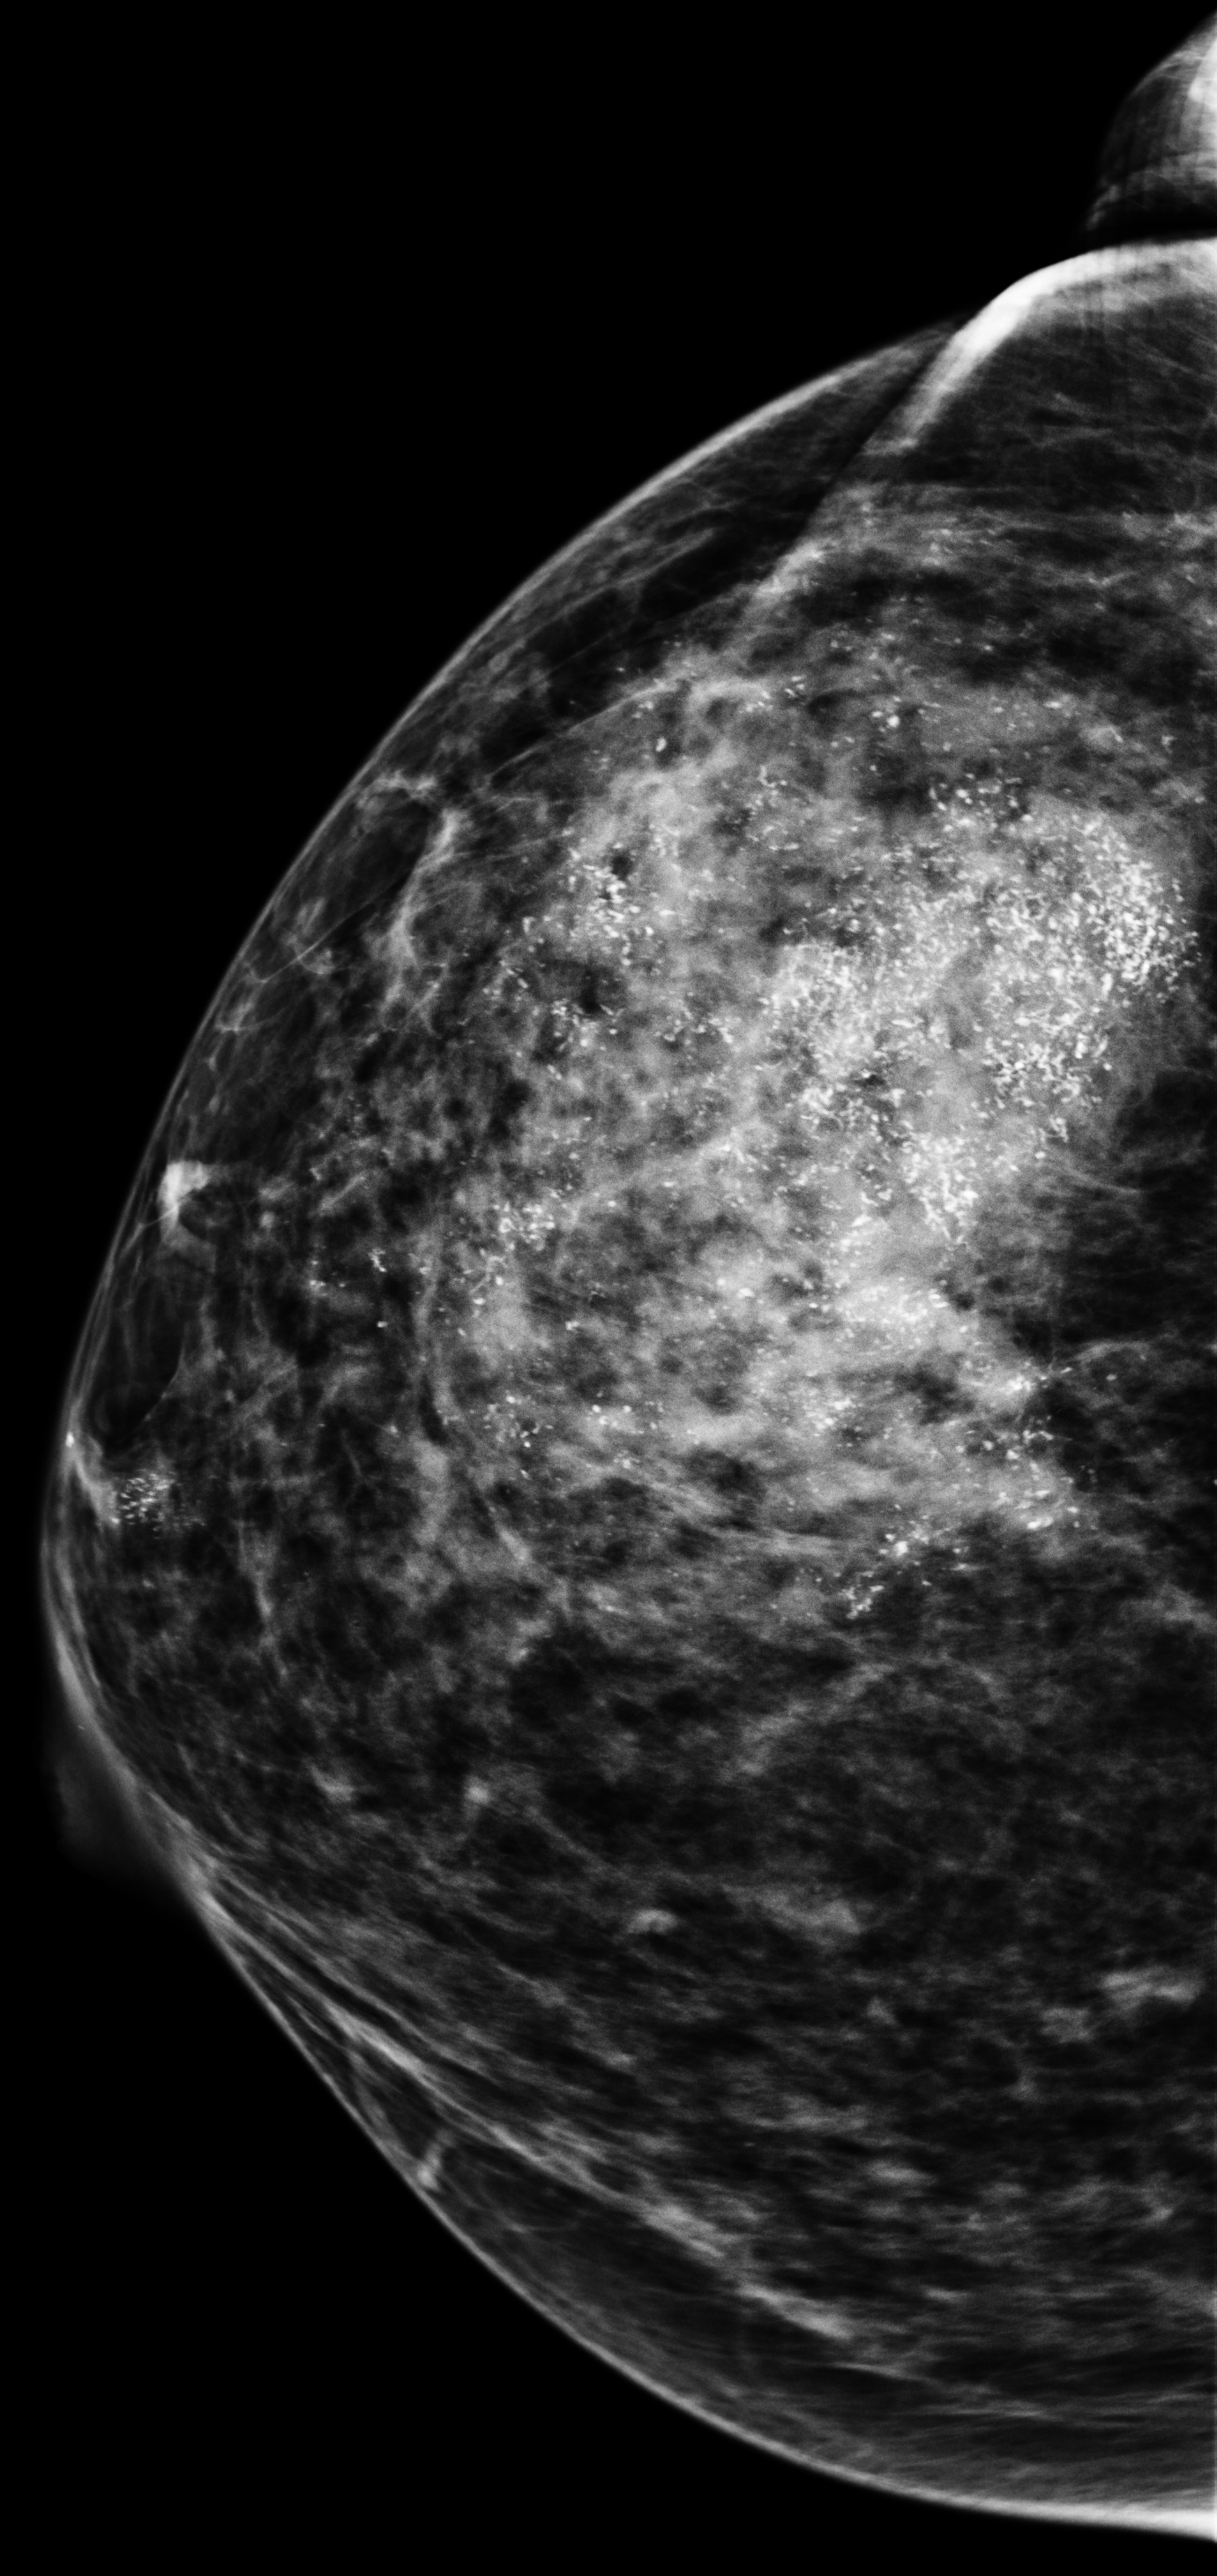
Craniocaudal (CC) view, right breast, digital mammogram.
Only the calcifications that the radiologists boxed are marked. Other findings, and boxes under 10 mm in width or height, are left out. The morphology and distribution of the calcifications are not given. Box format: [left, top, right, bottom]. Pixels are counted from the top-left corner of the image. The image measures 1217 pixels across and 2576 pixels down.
{"finding": "calcifications", "boxes": [[54, 476, 1198, 1664]]}